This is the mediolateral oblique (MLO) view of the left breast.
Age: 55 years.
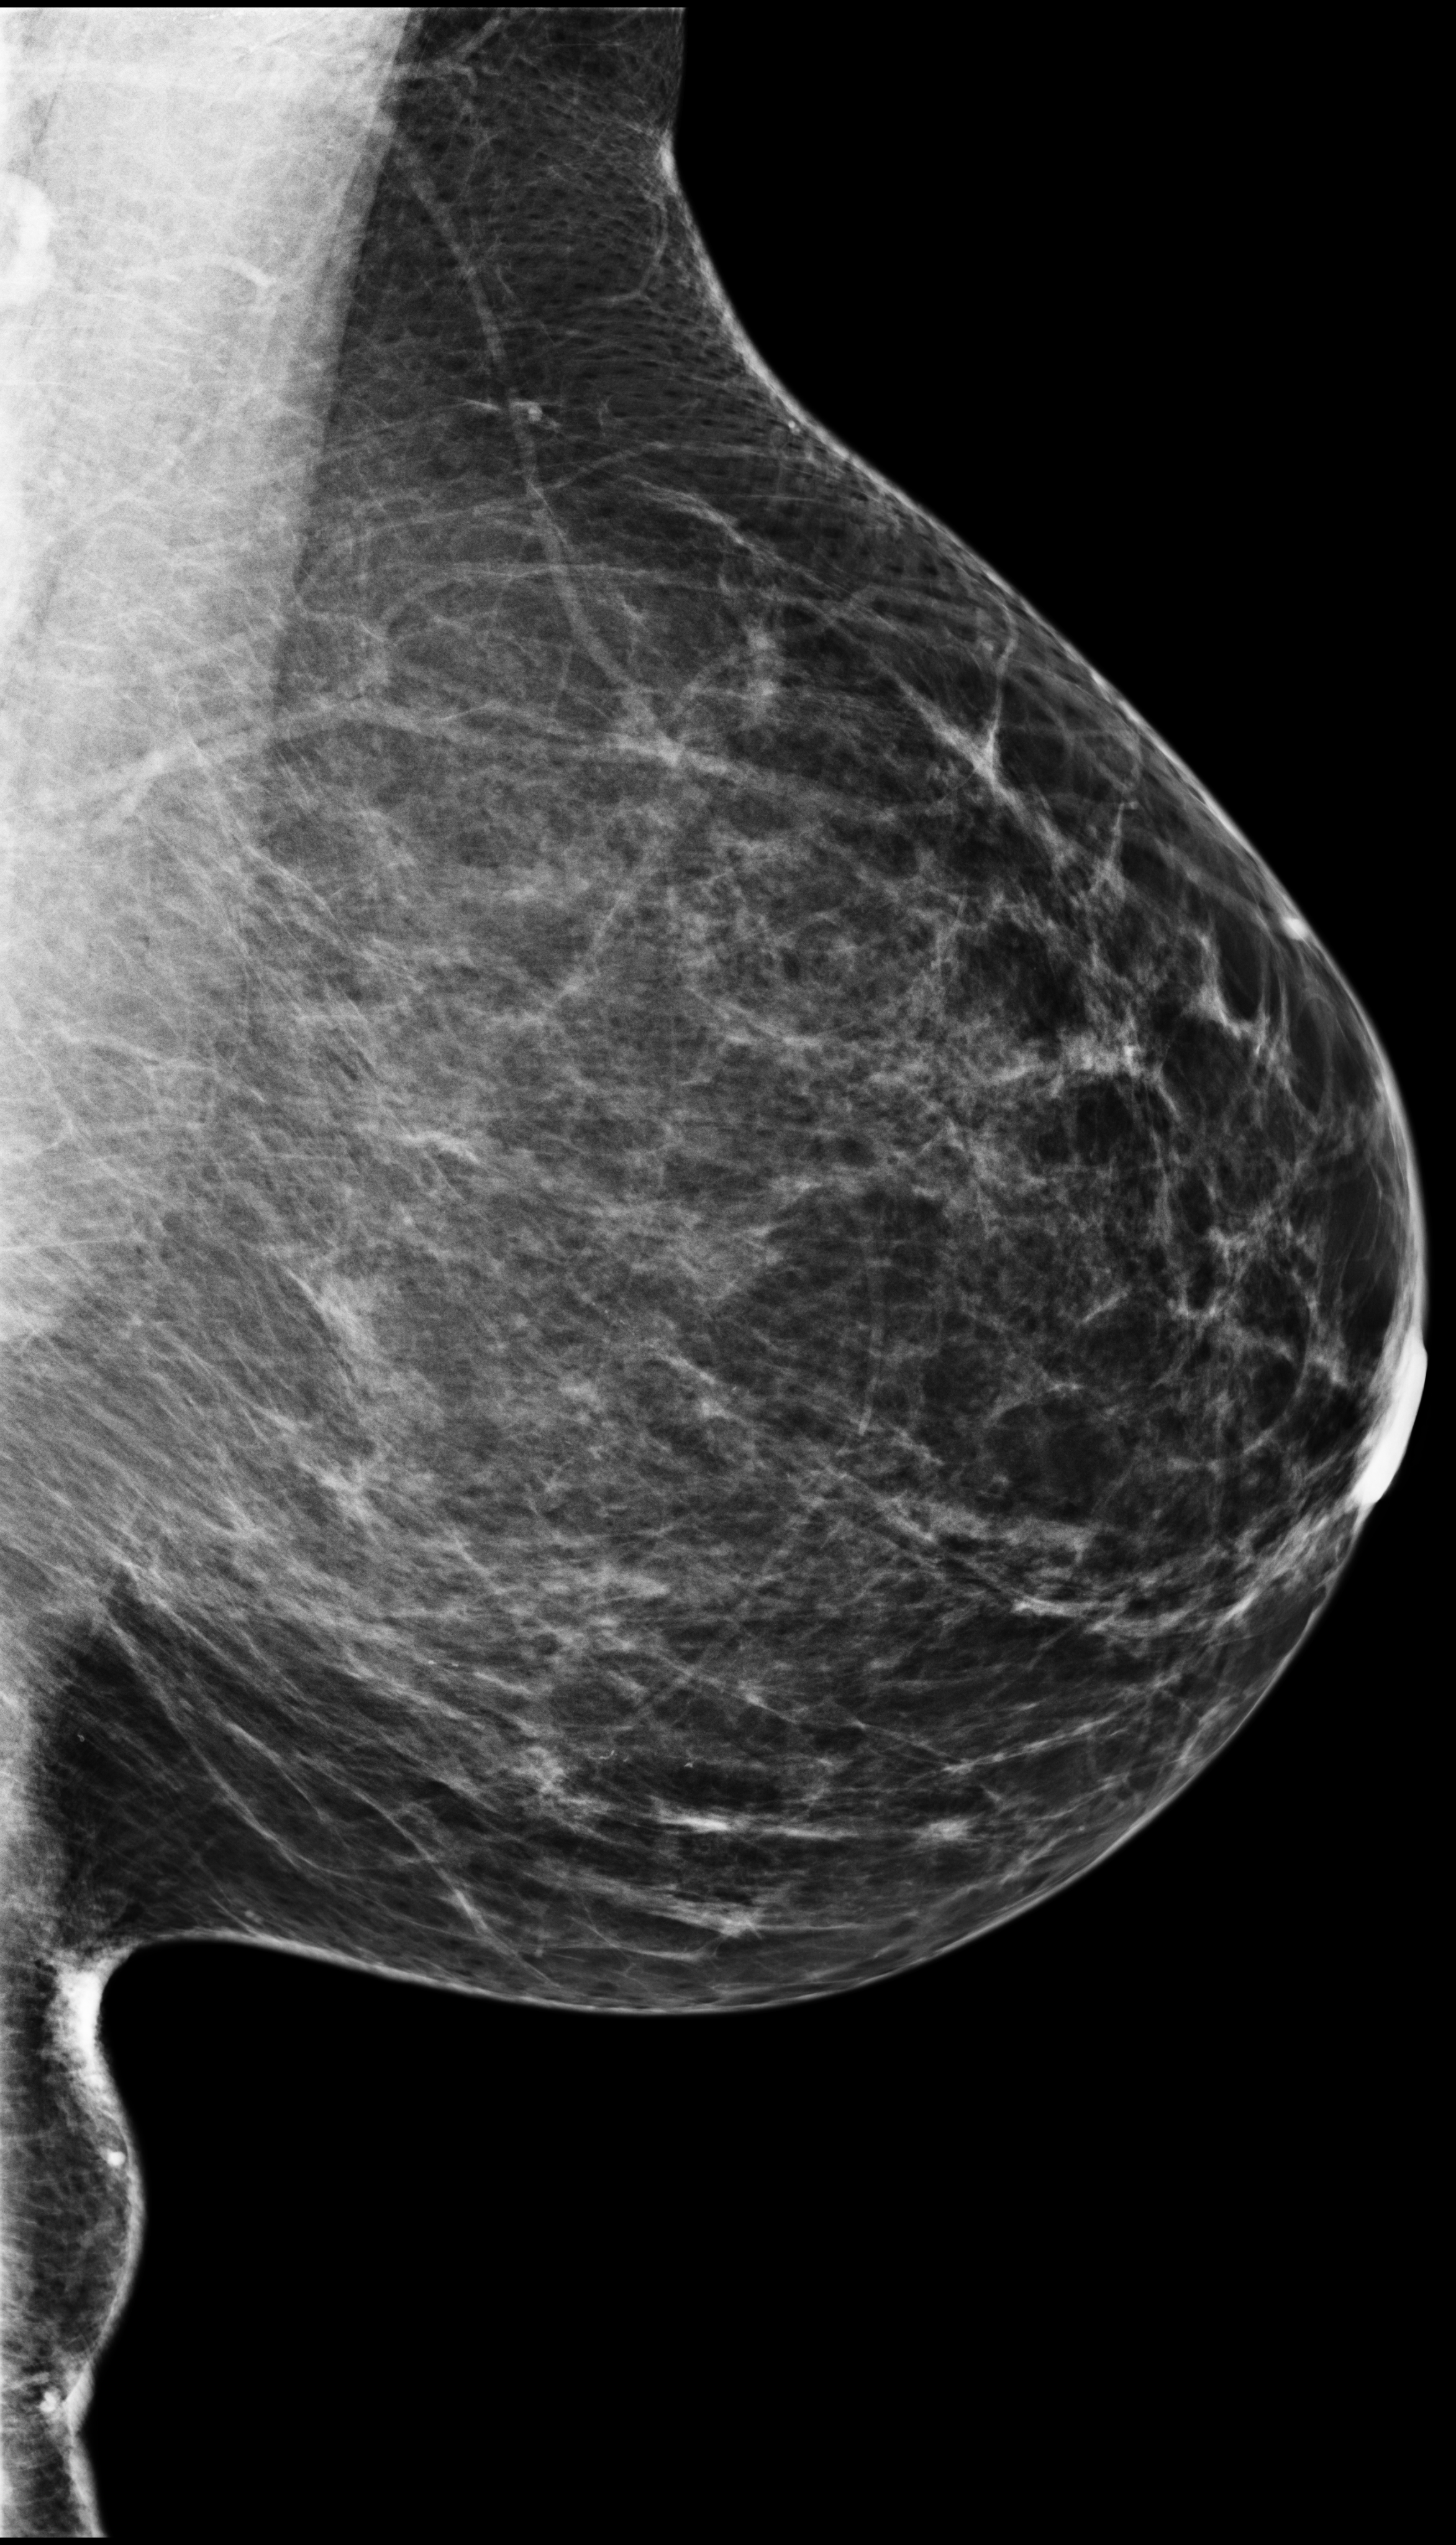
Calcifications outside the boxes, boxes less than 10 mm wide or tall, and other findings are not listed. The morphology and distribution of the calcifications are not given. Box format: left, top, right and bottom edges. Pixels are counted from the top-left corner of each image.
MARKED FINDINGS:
In image 1, two boxes mark microcalcifications, at (left=479, top=1702, right=736, bottom=1809) and (left=563, top=1266, right=747, bottom=1394).
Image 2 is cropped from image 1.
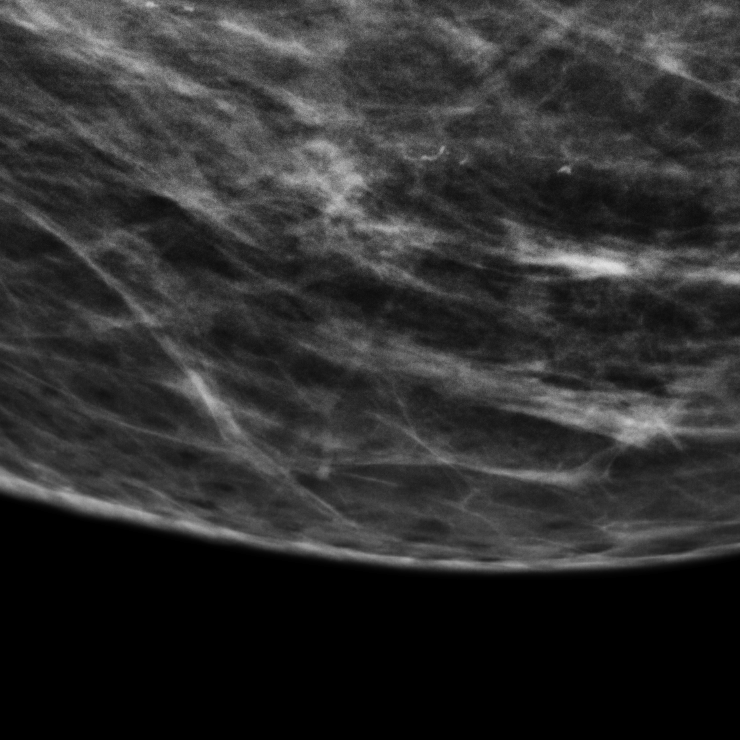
Within this crop (image 2) the box around the marked calcifications lies at (left=227, top=68, right=641, bottom=241).
Image 2 contains the first of the boxes listed for image 1.
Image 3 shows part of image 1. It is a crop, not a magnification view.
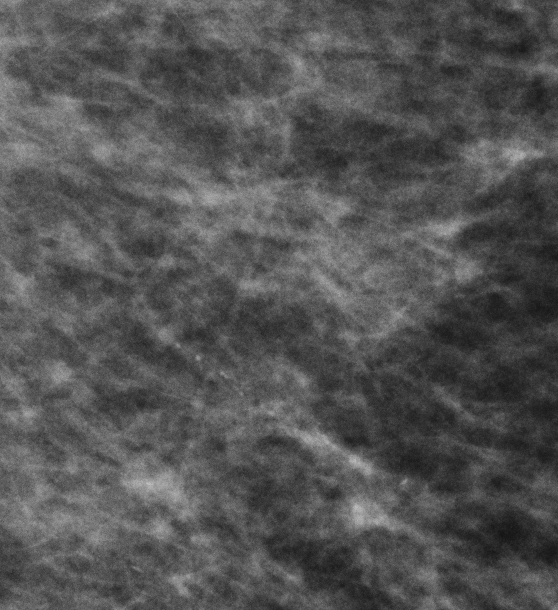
The marked calcifications lie within (left=129, top=284, right=425, bottom=491) in image 3.
Image 3 contains the second of the boxes listed for image 1.